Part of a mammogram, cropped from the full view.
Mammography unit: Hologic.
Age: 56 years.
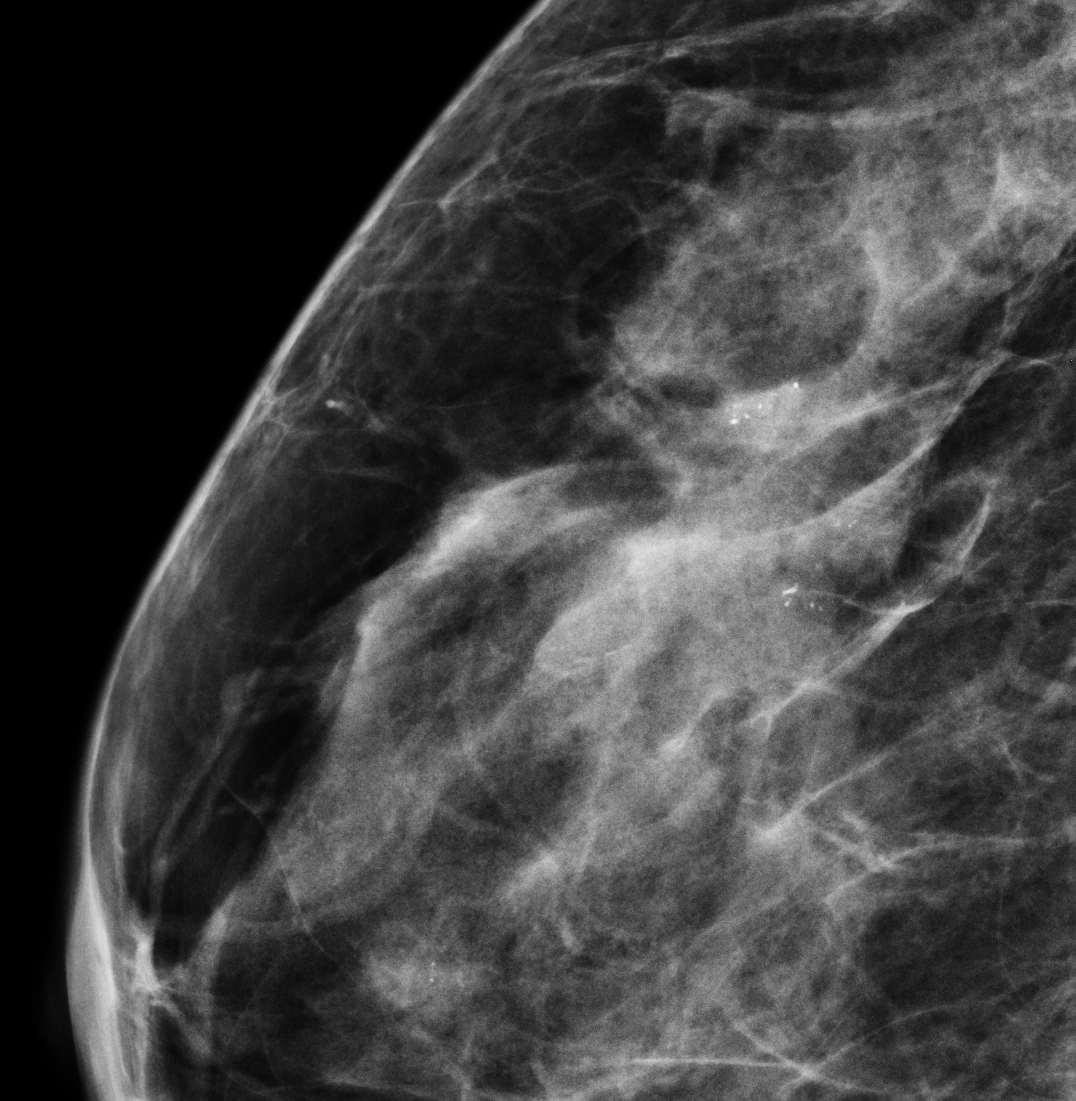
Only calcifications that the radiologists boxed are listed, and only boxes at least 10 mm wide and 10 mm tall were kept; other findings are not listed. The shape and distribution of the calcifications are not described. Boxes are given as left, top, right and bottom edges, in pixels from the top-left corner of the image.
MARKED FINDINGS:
Marked: microcalcifications, at (left=707, top=368, right=879, bottom=630).